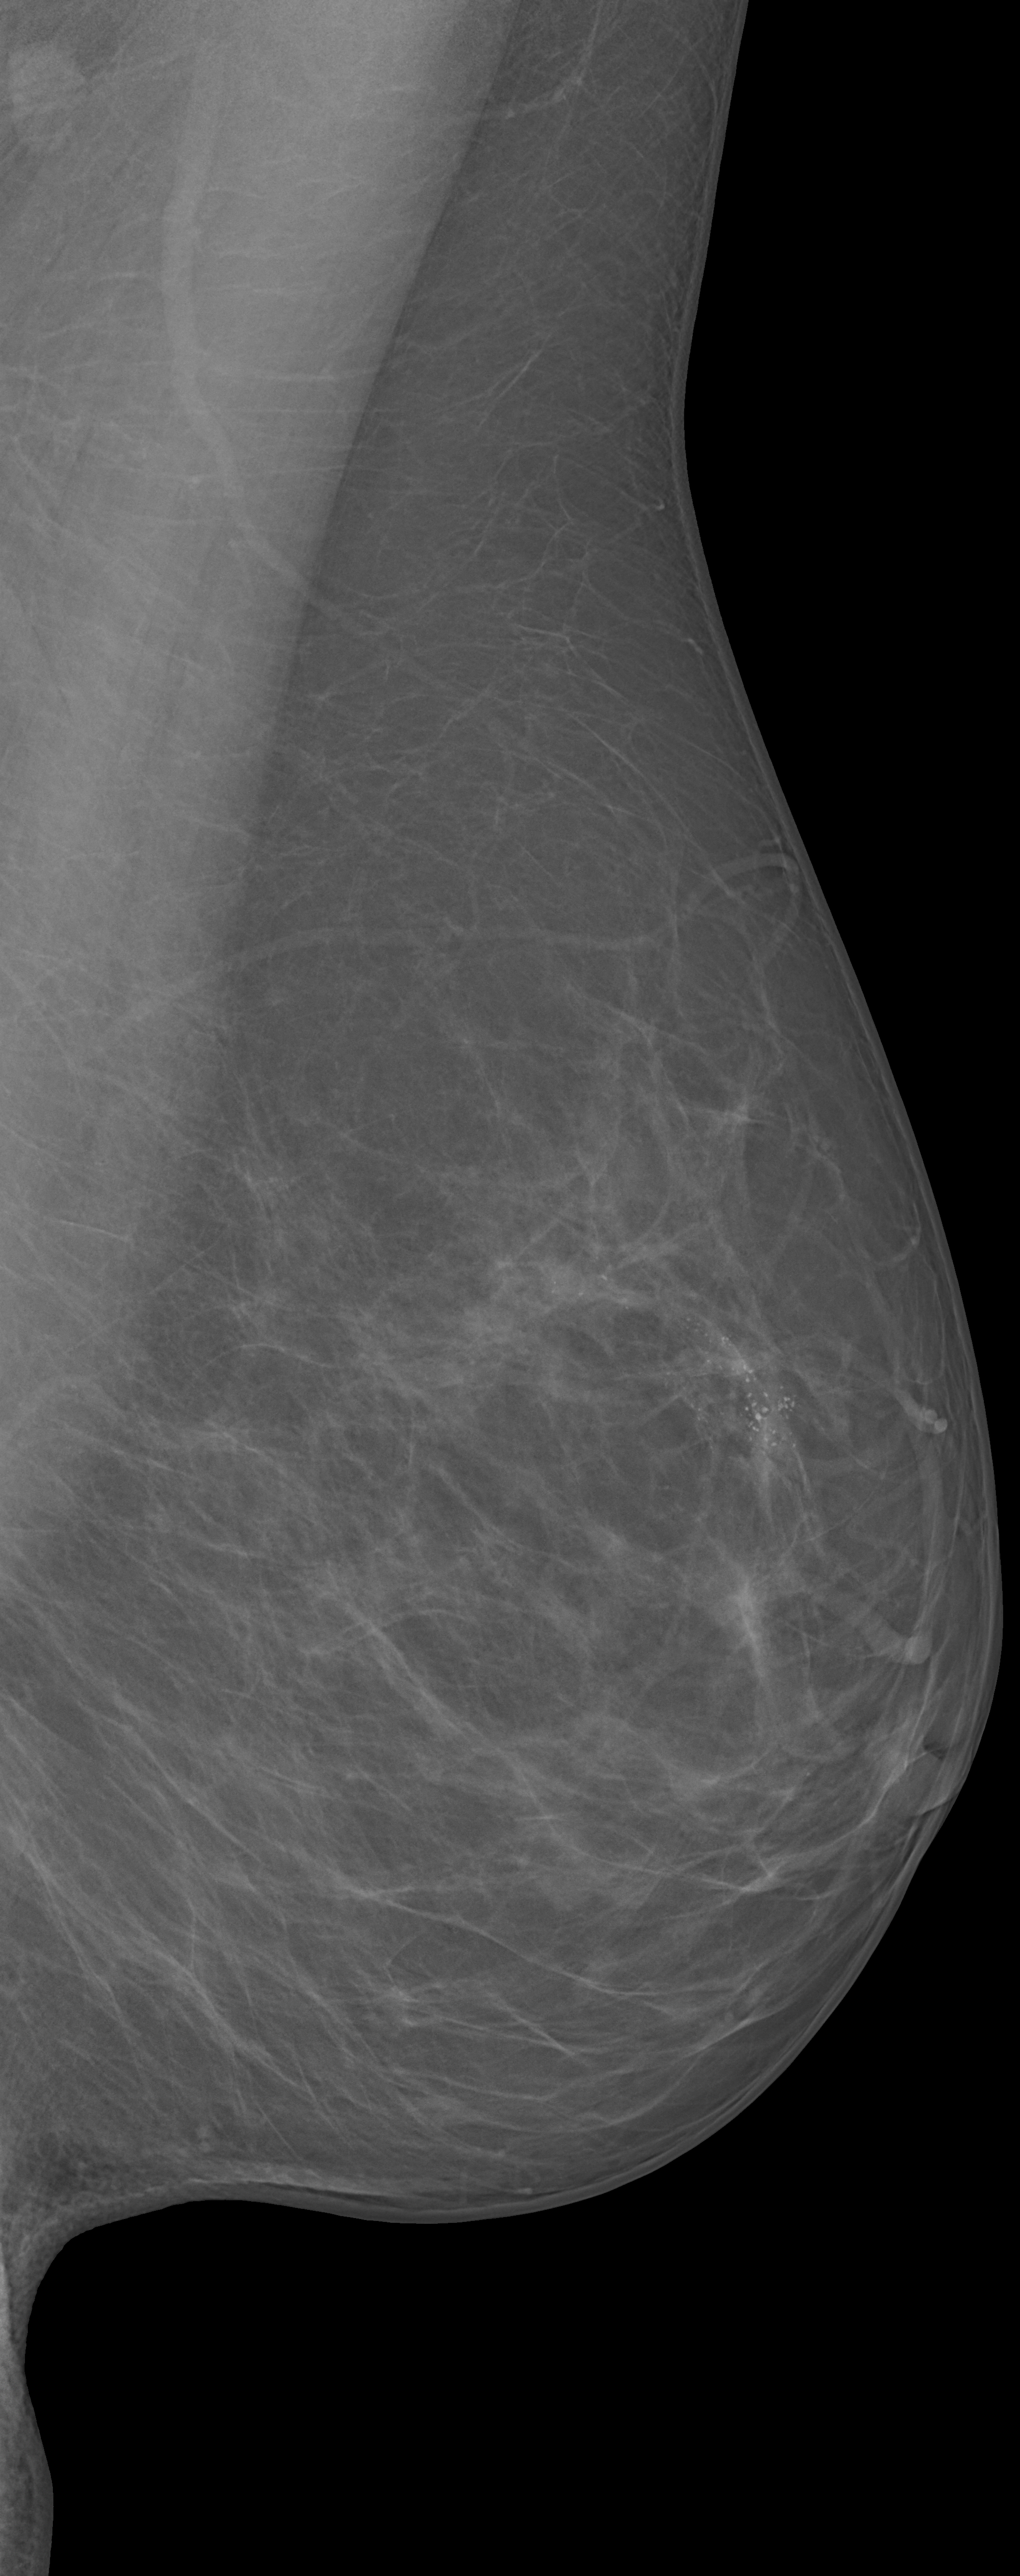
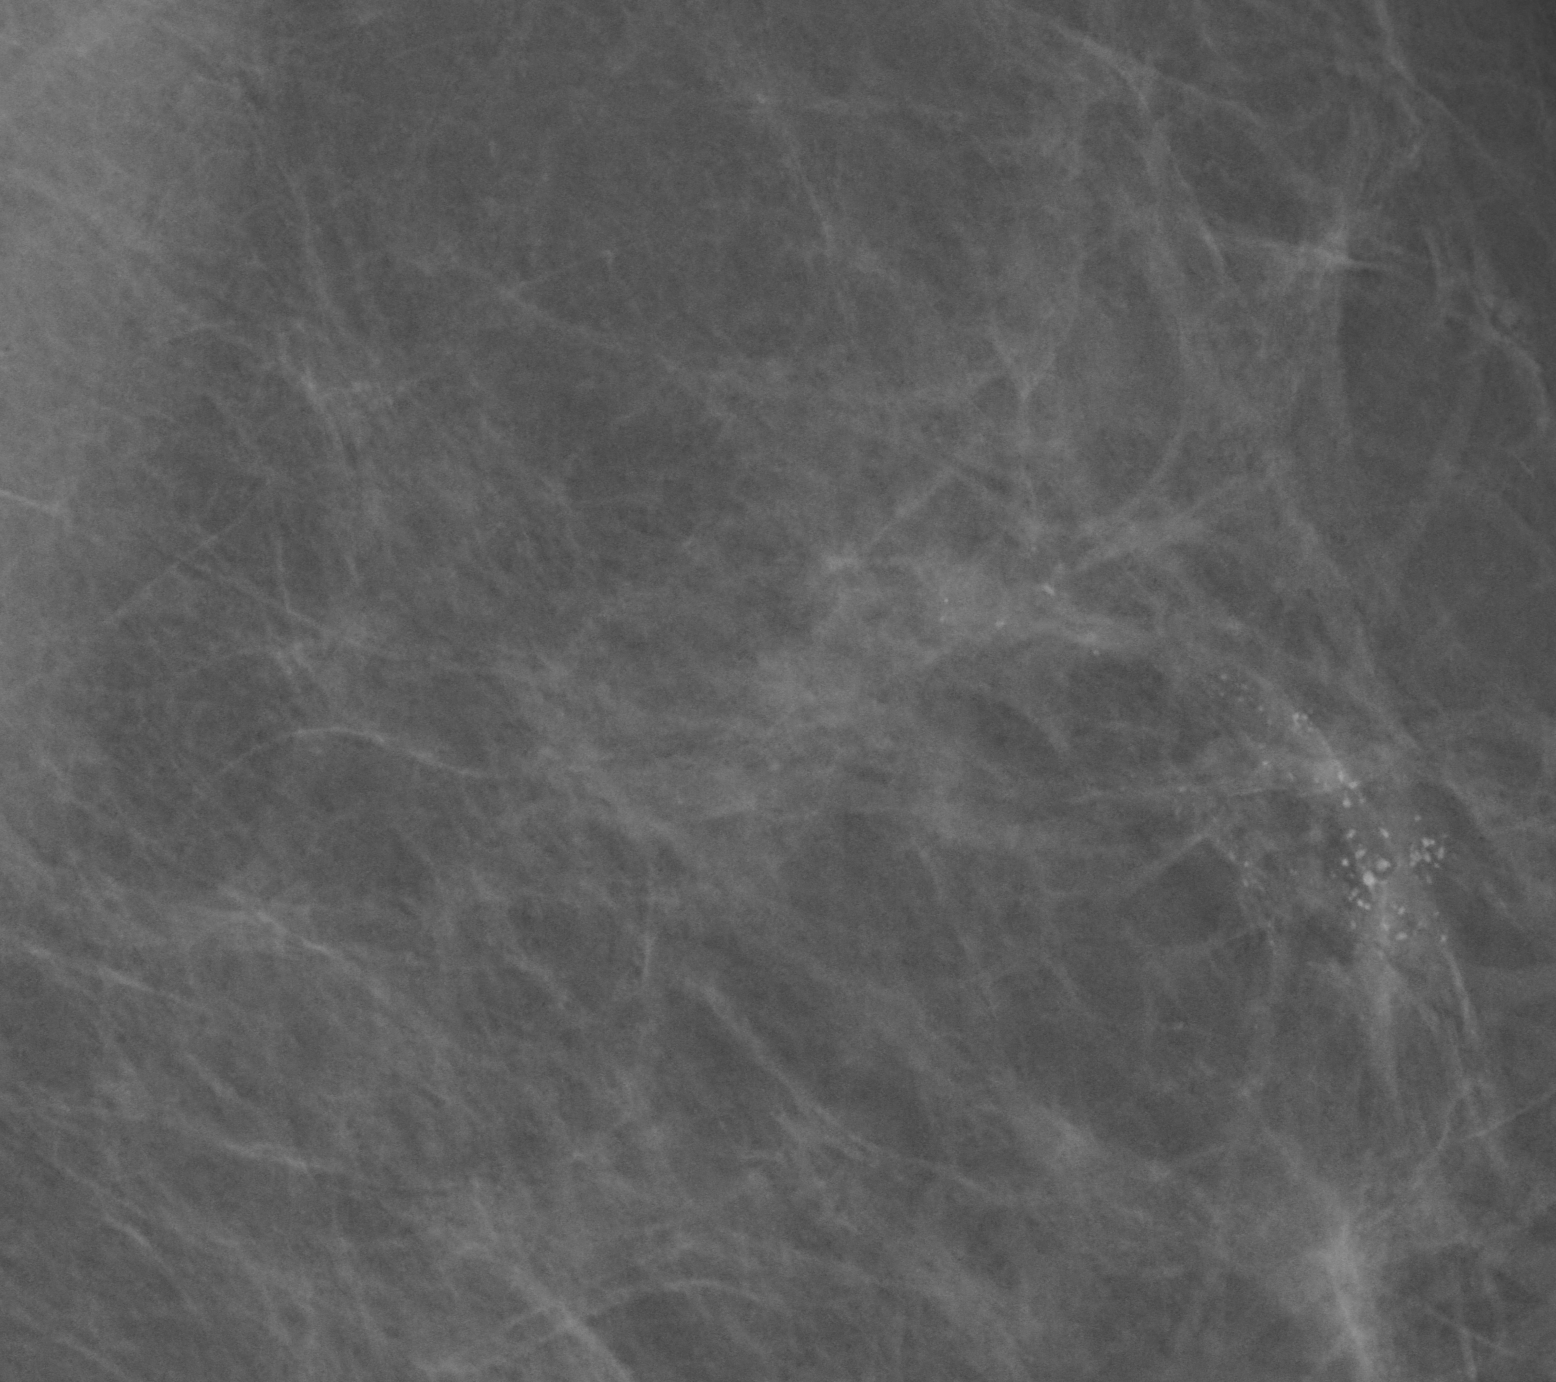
Examination: mammography. Left breast, MLO view.
The image comes from a Philips system.
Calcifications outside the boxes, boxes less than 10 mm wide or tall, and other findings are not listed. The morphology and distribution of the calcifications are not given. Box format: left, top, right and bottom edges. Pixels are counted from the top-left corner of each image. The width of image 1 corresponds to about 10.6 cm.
{"image": 1, "finding": "calcifications", "boxes": [{"left": 545, "top": 1252, "right": 811, "bottom": 1501}], "box_sizes": ["28 x 26 mm"]}
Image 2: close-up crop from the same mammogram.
{"image": 2, "finding": "calcifications", "boxes": [{"left": 926, "top": 536, "right": 1478, "bottom": 1054}]}